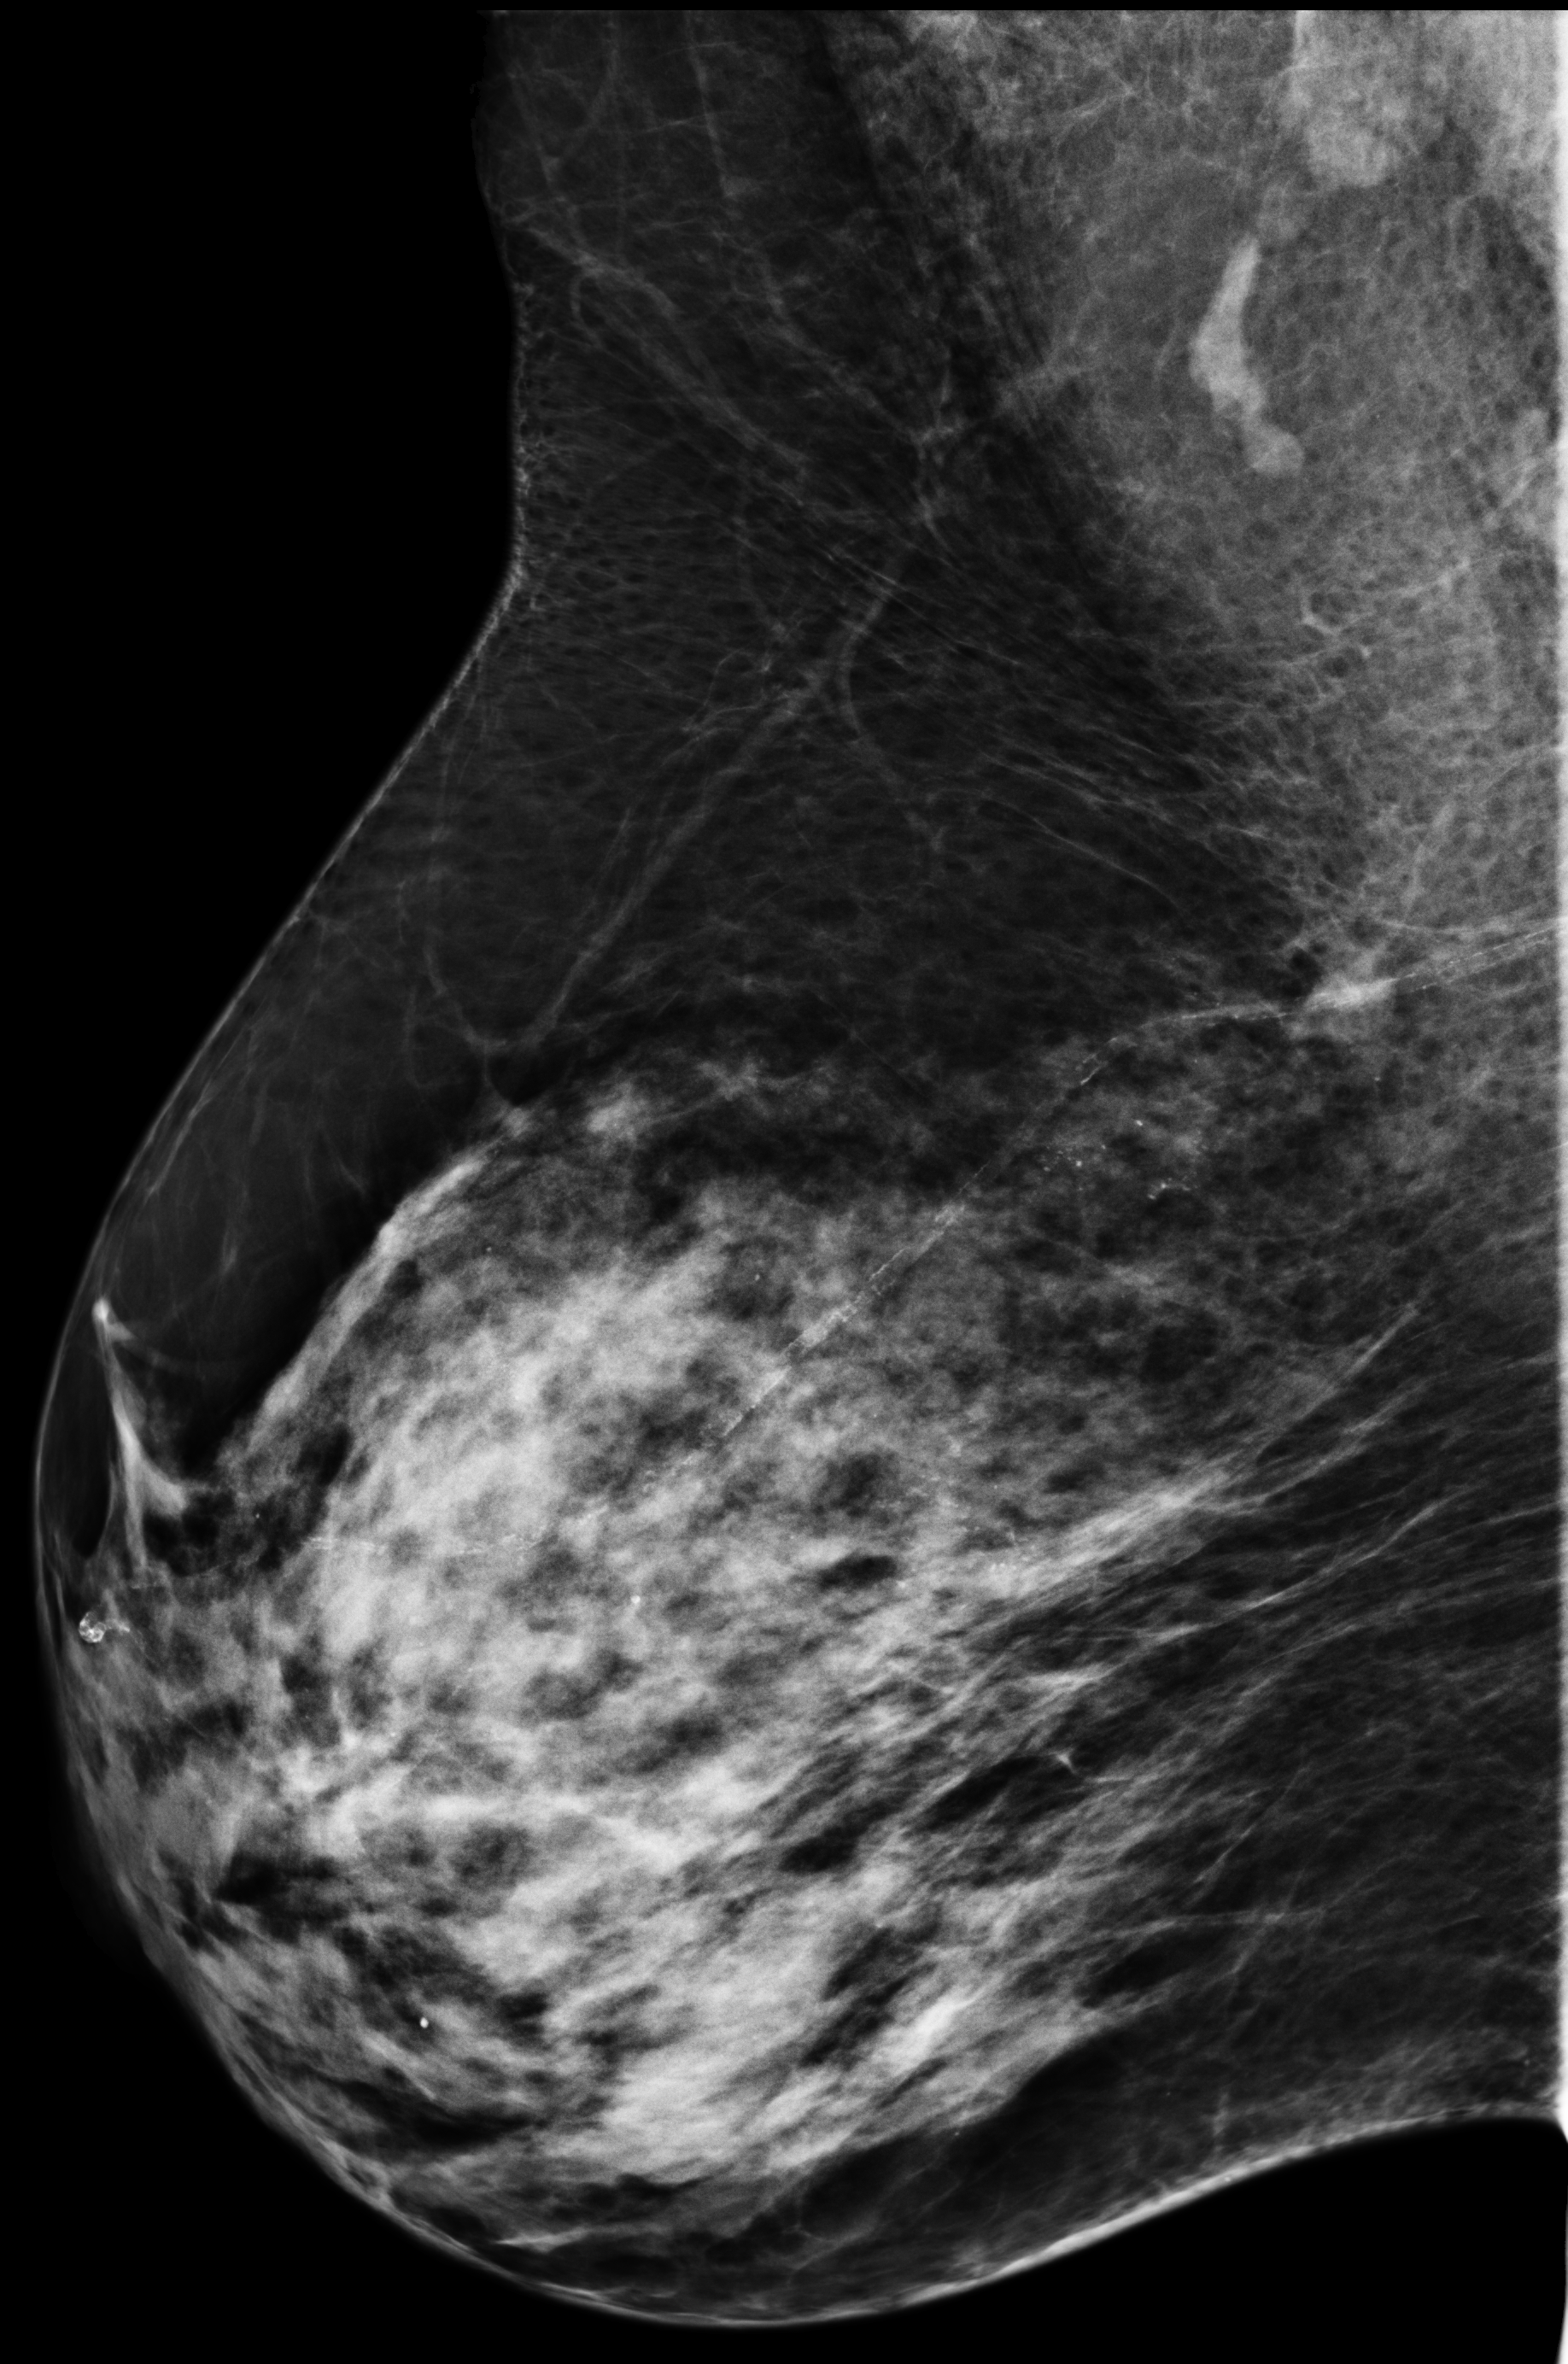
This is the MLO view of the right breast.
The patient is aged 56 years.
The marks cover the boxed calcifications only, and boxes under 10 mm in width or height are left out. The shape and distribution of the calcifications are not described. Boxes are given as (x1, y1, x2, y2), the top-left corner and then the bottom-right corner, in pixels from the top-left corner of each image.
Calcifications are marked in image 1 (two boxes): (912, 1467, 1130, 1614) and (1017, 1017, 1283, 1204).
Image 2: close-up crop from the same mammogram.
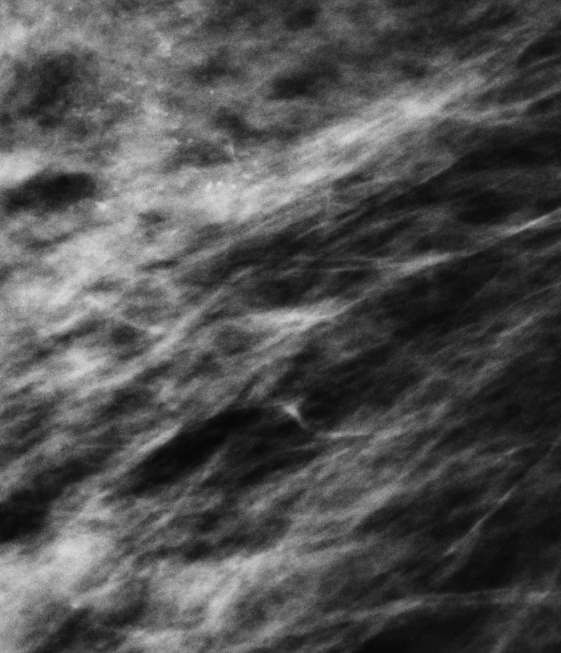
In image 2, the box around the marked calcifications lies at (114, 69, 369, 241).
Image 2 contains the first of the boxes listed for image 1.
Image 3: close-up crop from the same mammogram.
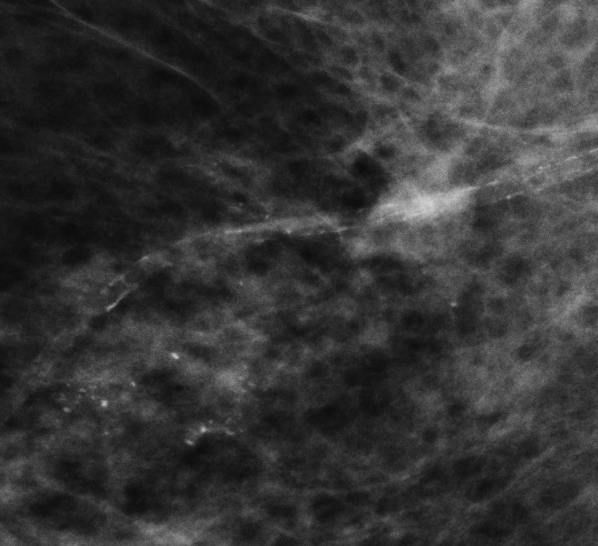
In image 3, the box around the marked calcifications lies at (32, 232, 343, 451).
Image 3 contains the second of the boxes listed for image 1.